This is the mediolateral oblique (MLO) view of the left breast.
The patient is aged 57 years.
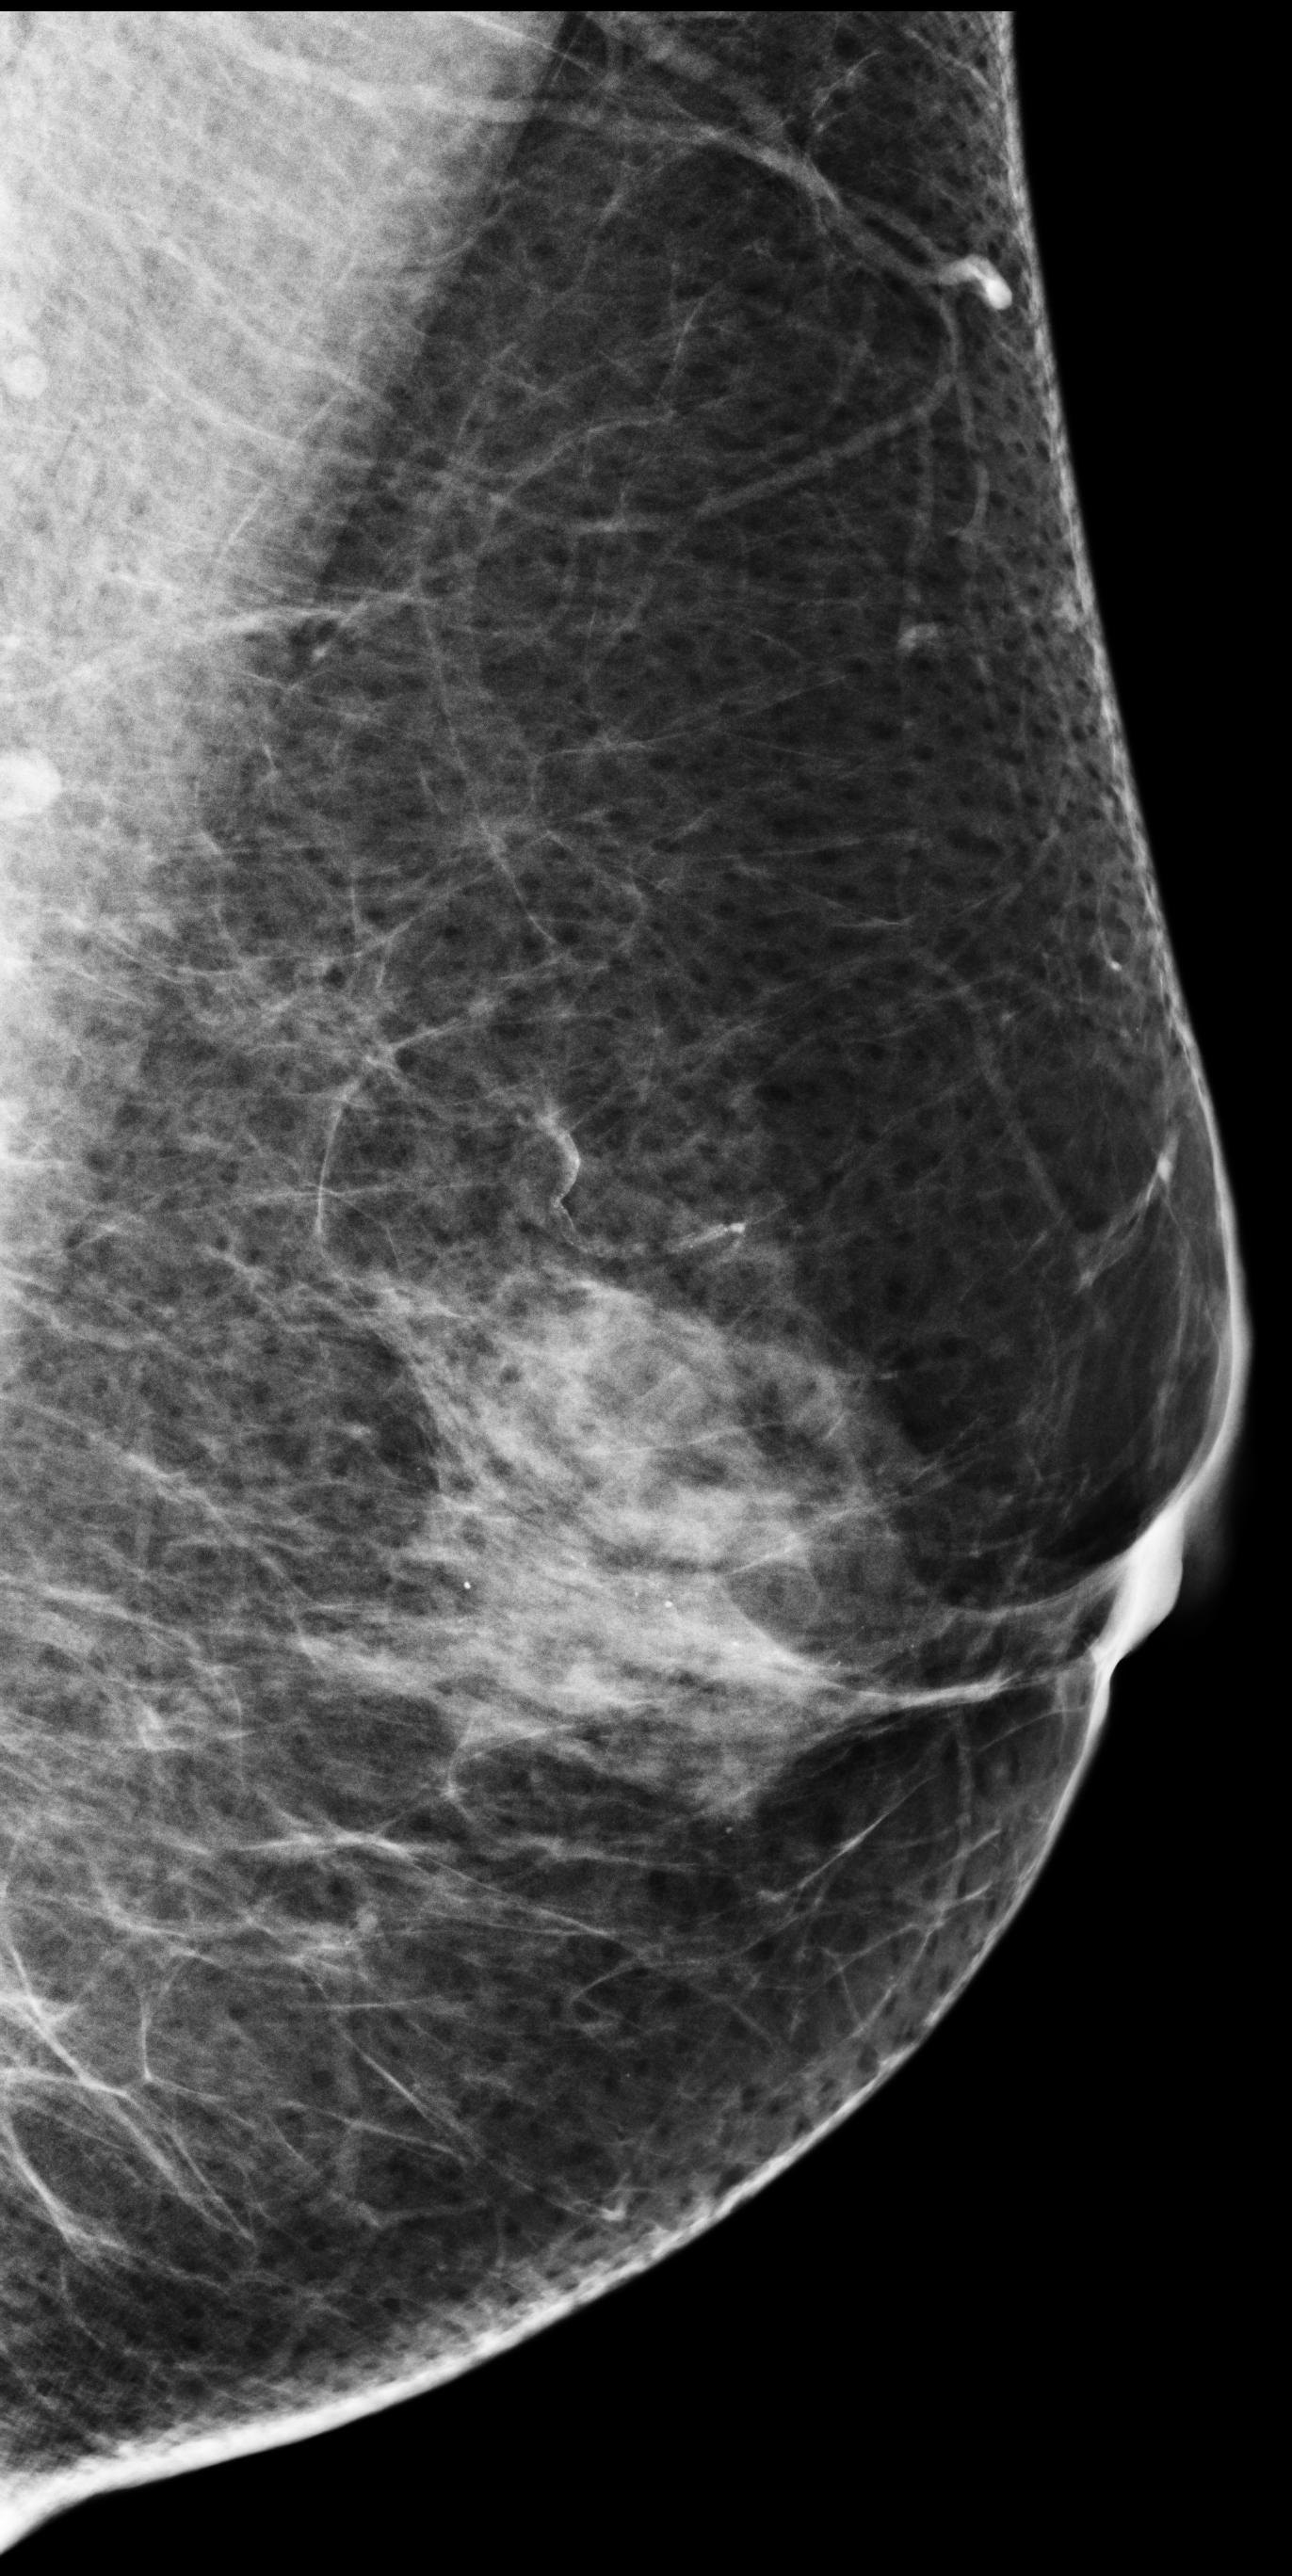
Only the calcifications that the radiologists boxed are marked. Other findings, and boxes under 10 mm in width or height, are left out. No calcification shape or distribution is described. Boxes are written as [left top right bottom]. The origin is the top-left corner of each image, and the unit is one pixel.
Microcalcifications are marked in image 1 (one box): [378 1443 1004 1703].
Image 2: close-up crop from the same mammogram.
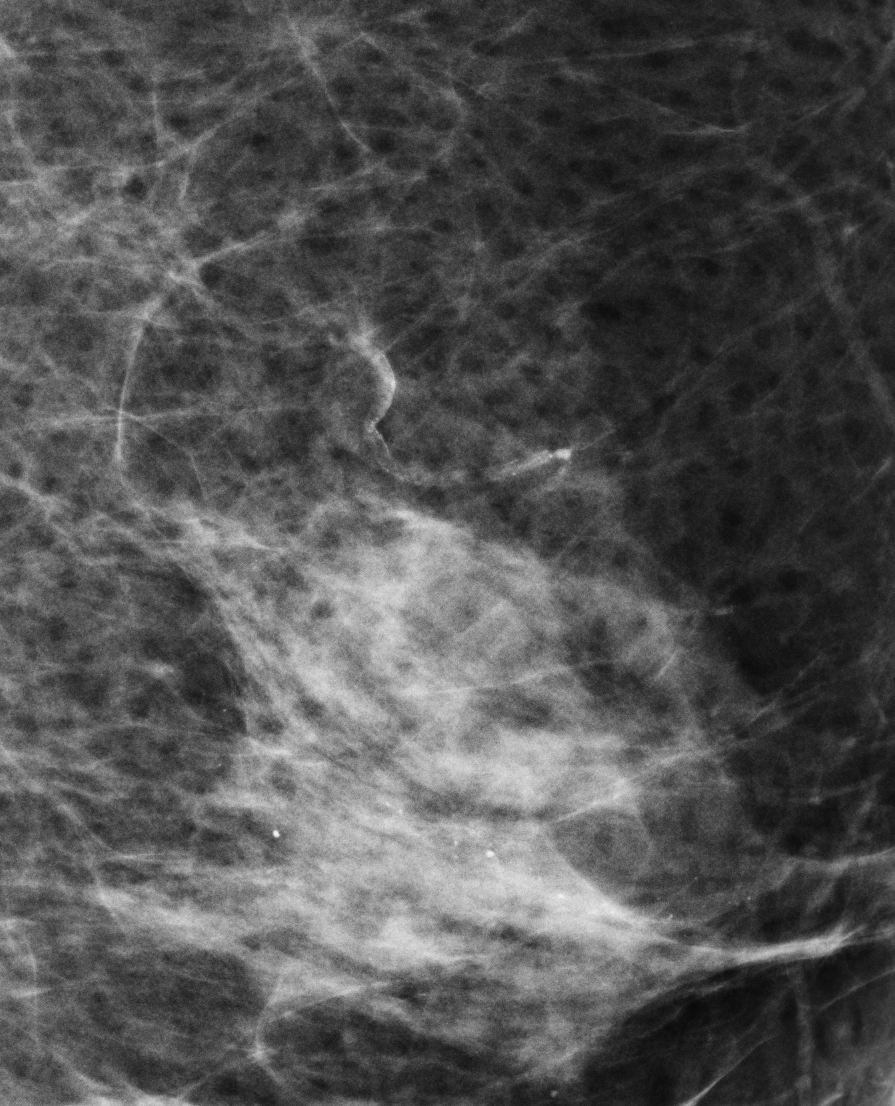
The radiologists marked microcalcifications in image 2: [181 683 846 959].